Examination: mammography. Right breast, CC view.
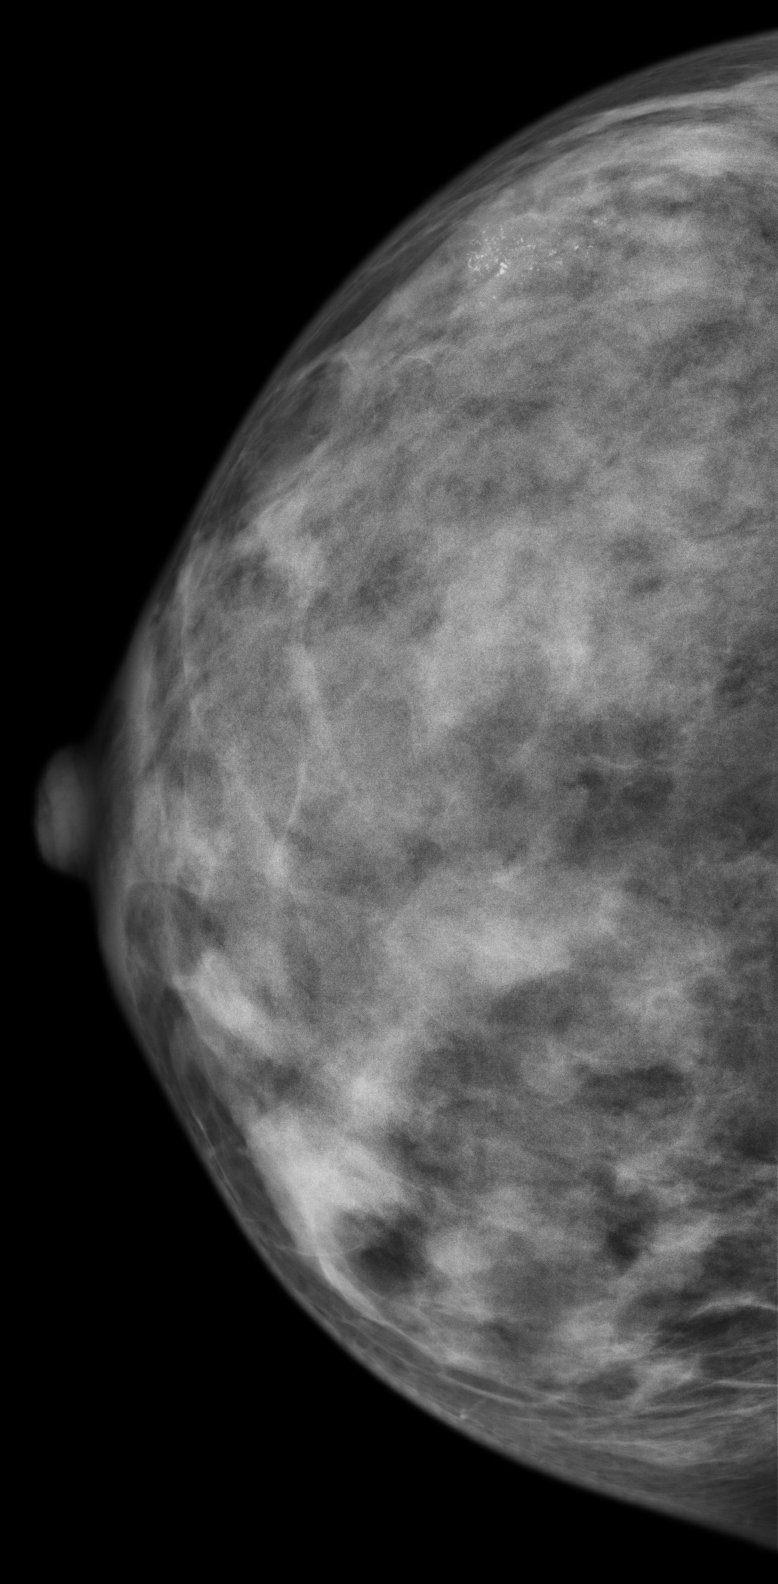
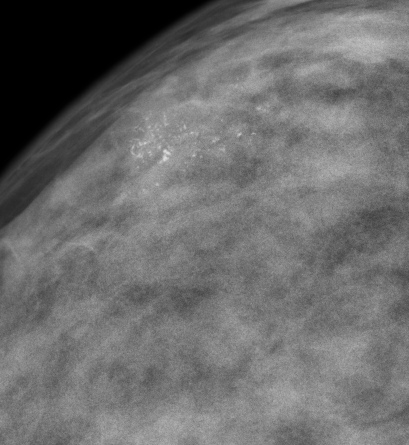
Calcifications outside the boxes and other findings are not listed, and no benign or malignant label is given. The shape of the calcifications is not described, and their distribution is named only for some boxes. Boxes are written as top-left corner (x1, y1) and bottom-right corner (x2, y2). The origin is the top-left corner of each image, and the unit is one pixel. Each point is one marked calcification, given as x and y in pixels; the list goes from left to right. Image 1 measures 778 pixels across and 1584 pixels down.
The radiologists marked microcalcifications in image 1: (x1=453, y1=193, x2=611, y2=309).
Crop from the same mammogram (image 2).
Within this crop (image 2) the box around the marked calcifications lies at (x1=116, y1=80, x2=274, y2=196).
The radiologists marked 21 calcifications individually in image 2, at (x=132, y=147), (x=137, y=167), (x=139, y=155), (x=144, y=143), (x=147, y=118), (x=149, y=127), (x=157, y=129), (x=157, y=184), (x=160, y=136), (x=165, y=151), (x=165, y=158), (x=166, y=124), (x=184, y=126), (x=192, y=132), (x=193, y=155), (x=201, y=156), (x=214, y=140), (x=222, y=120), (x=239, y=134), (x=253, y=133), (x=258, y=108).